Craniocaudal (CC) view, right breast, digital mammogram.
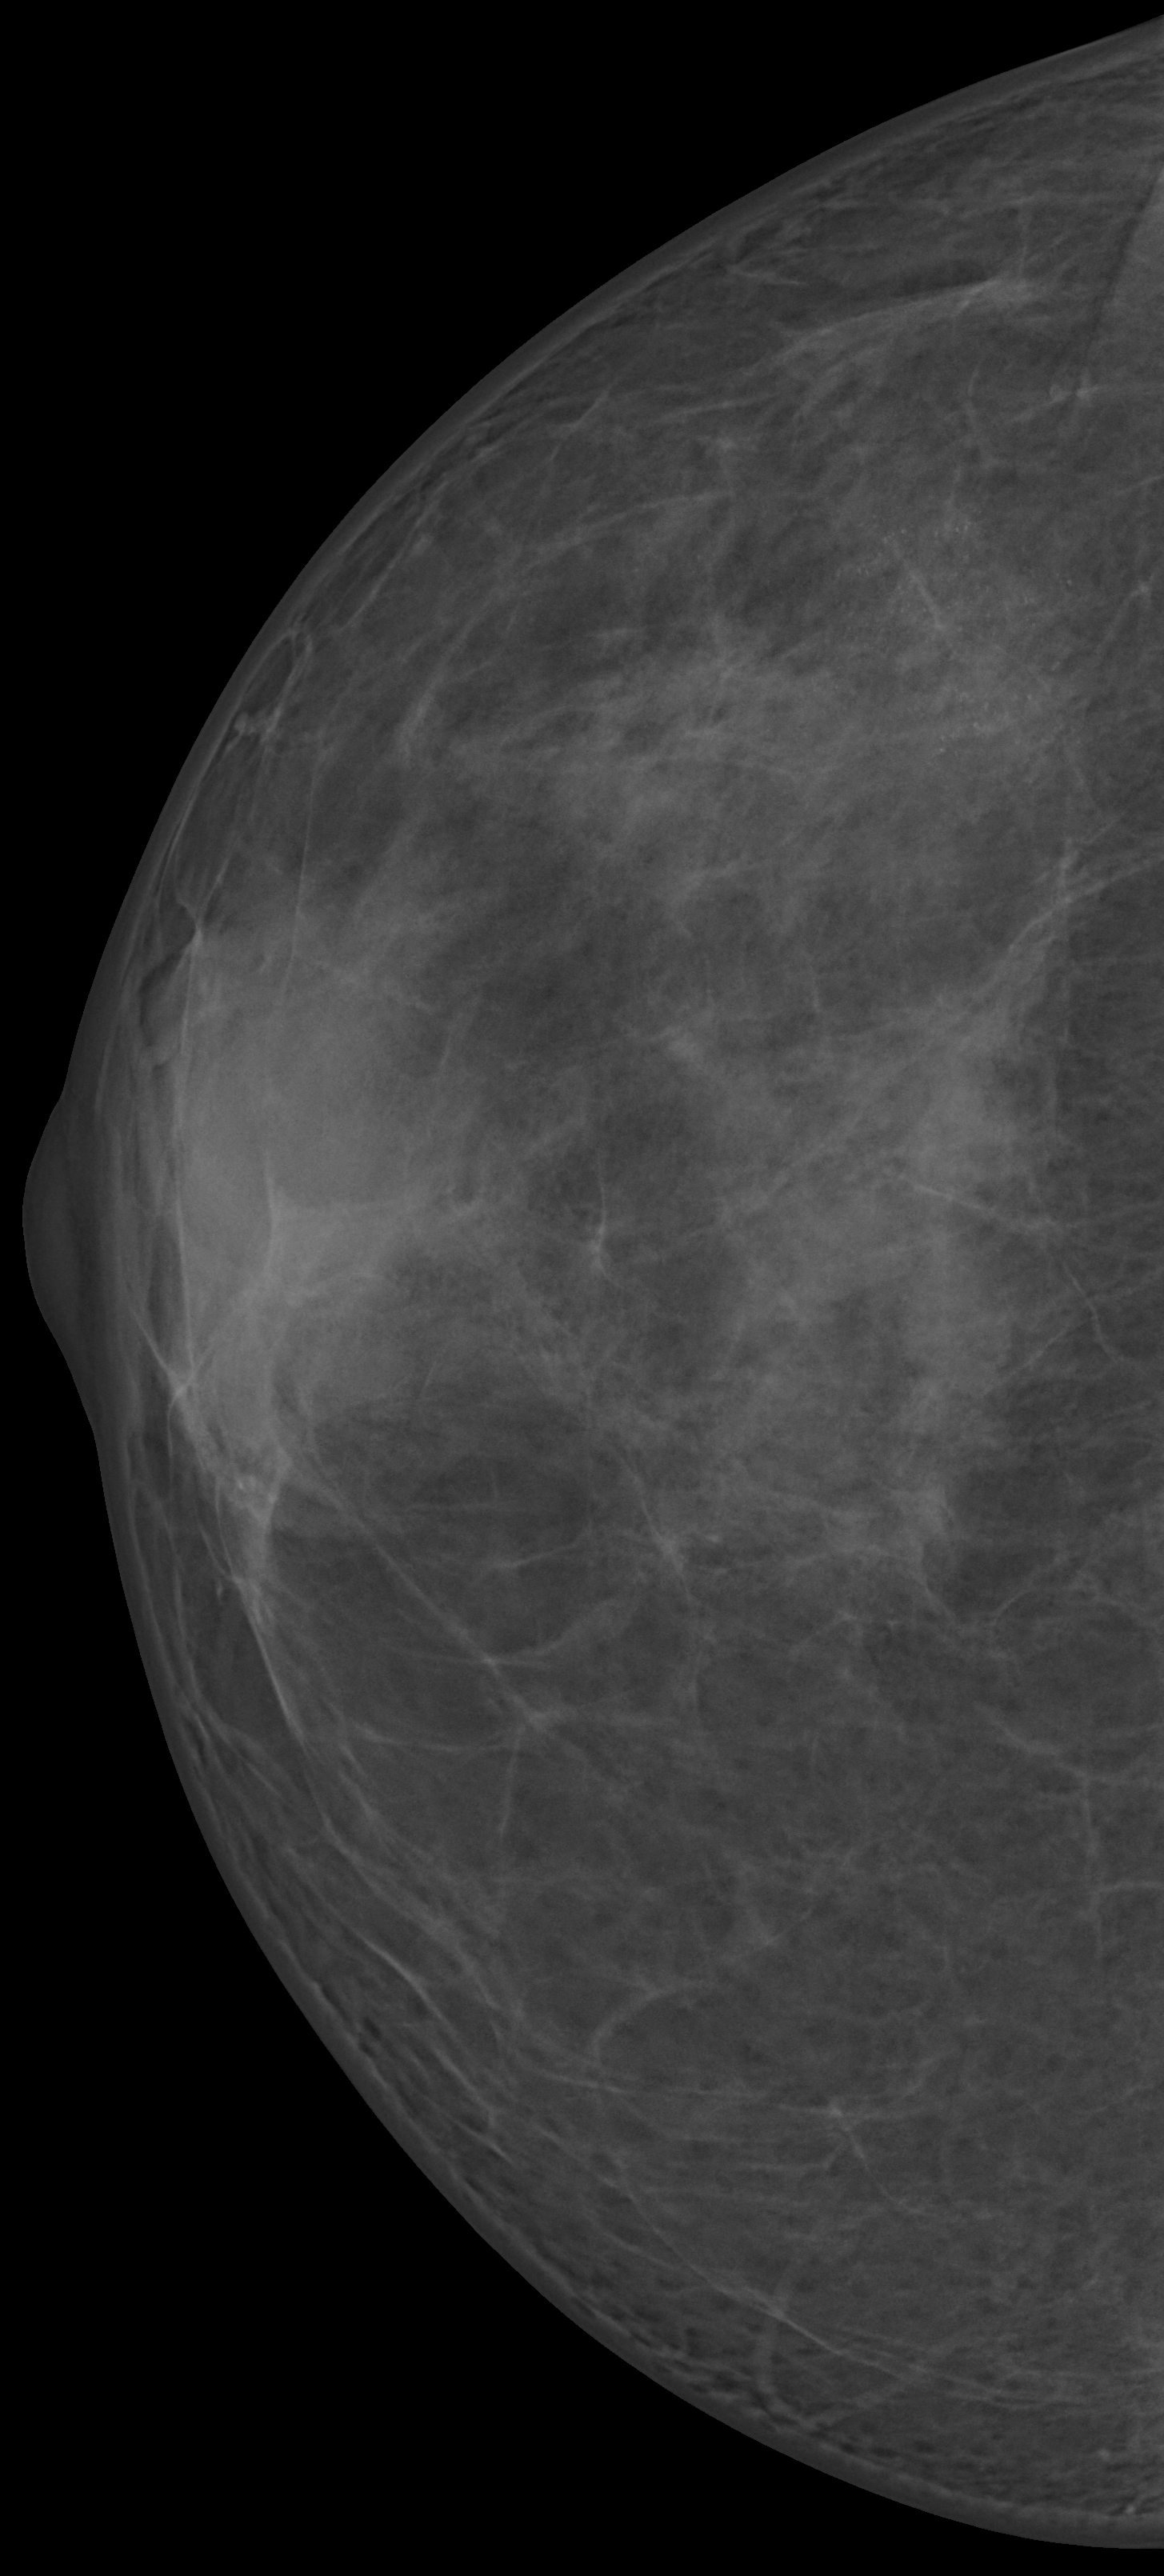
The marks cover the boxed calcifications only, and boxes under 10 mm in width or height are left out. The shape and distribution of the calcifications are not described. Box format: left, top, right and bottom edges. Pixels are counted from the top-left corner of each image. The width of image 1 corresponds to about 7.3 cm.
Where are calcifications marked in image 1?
Marked in image 1: microcalcifications, at (left=861, top=518, right=1087, bottom=771).
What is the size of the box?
The box measures about 14 x 16 mm (width x height).
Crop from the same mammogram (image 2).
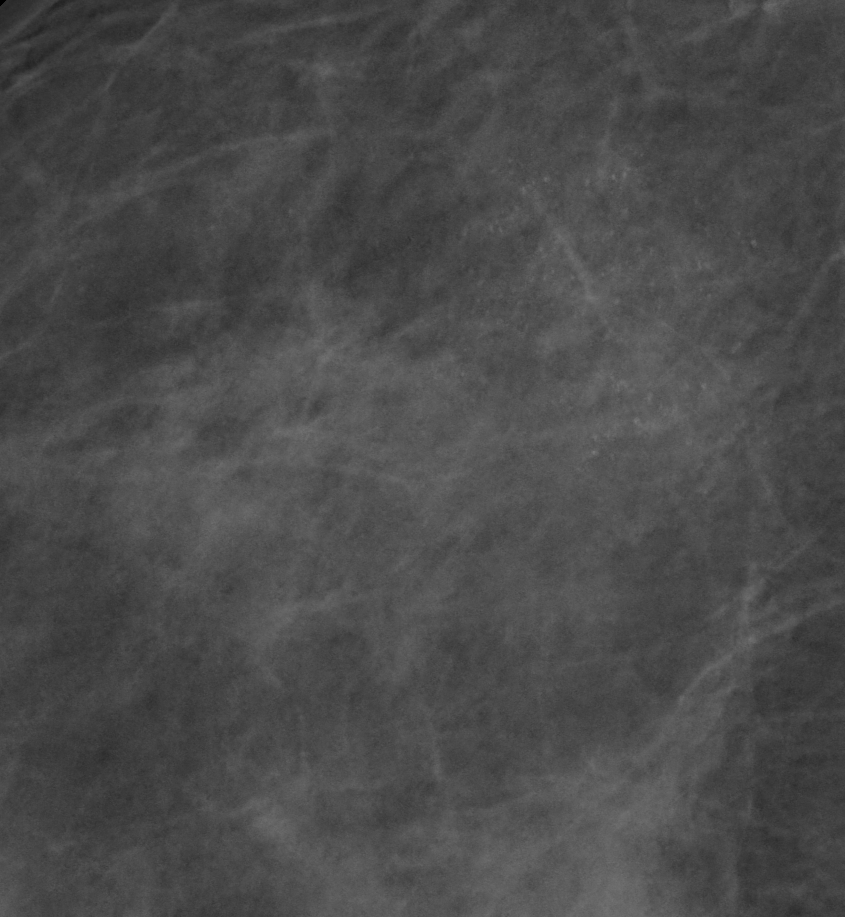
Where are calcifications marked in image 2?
The marked calcifications lie within (left=493, top=162, right=776, bottom=479) in image 2.